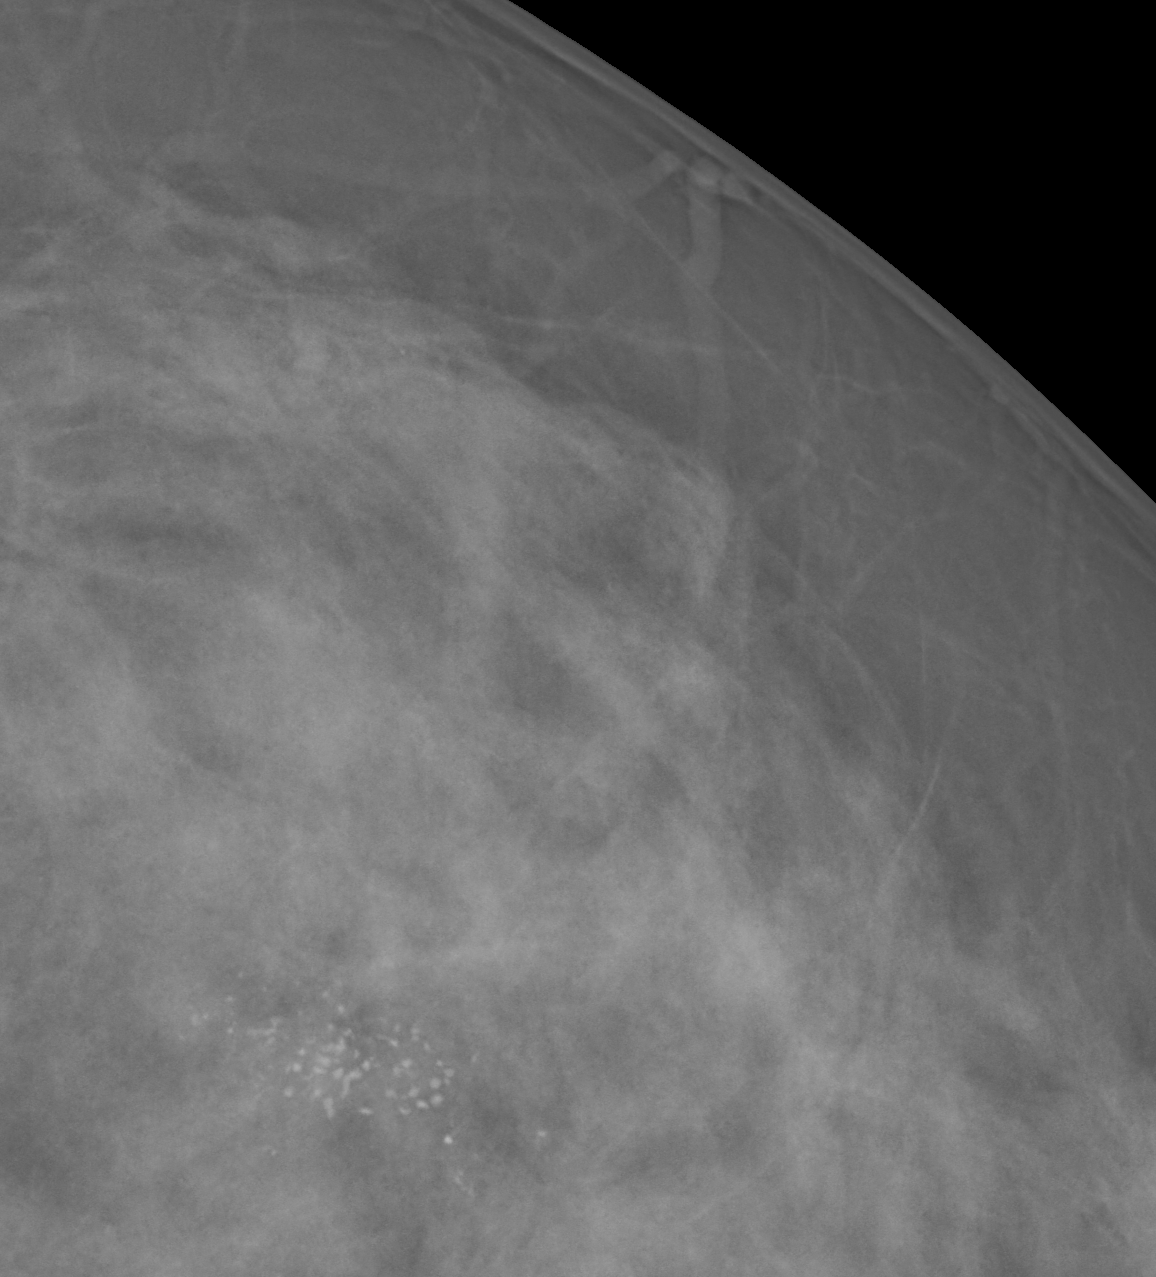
Close-up crop from a mammogram.
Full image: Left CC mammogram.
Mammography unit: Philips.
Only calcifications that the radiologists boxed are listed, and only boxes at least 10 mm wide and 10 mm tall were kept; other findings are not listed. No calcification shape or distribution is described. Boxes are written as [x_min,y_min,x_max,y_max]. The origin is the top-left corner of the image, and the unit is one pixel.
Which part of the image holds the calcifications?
In the image, one box marks microcalcifications, at [175,945,554,1211].